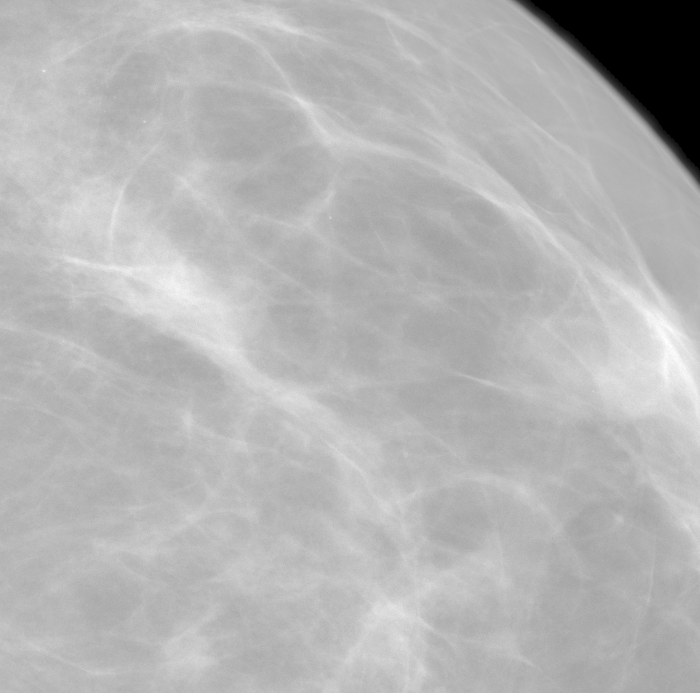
Part of a mammogram, cropped from the full view.
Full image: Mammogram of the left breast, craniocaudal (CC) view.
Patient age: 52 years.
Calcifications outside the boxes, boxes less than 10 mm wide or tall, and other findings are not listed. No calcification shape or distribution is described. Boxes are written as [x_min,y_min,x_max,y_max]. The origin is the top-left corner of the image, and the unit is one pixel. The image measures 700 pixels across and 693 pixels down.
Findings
The radiologists marked calcifications: [27,48,196,167].